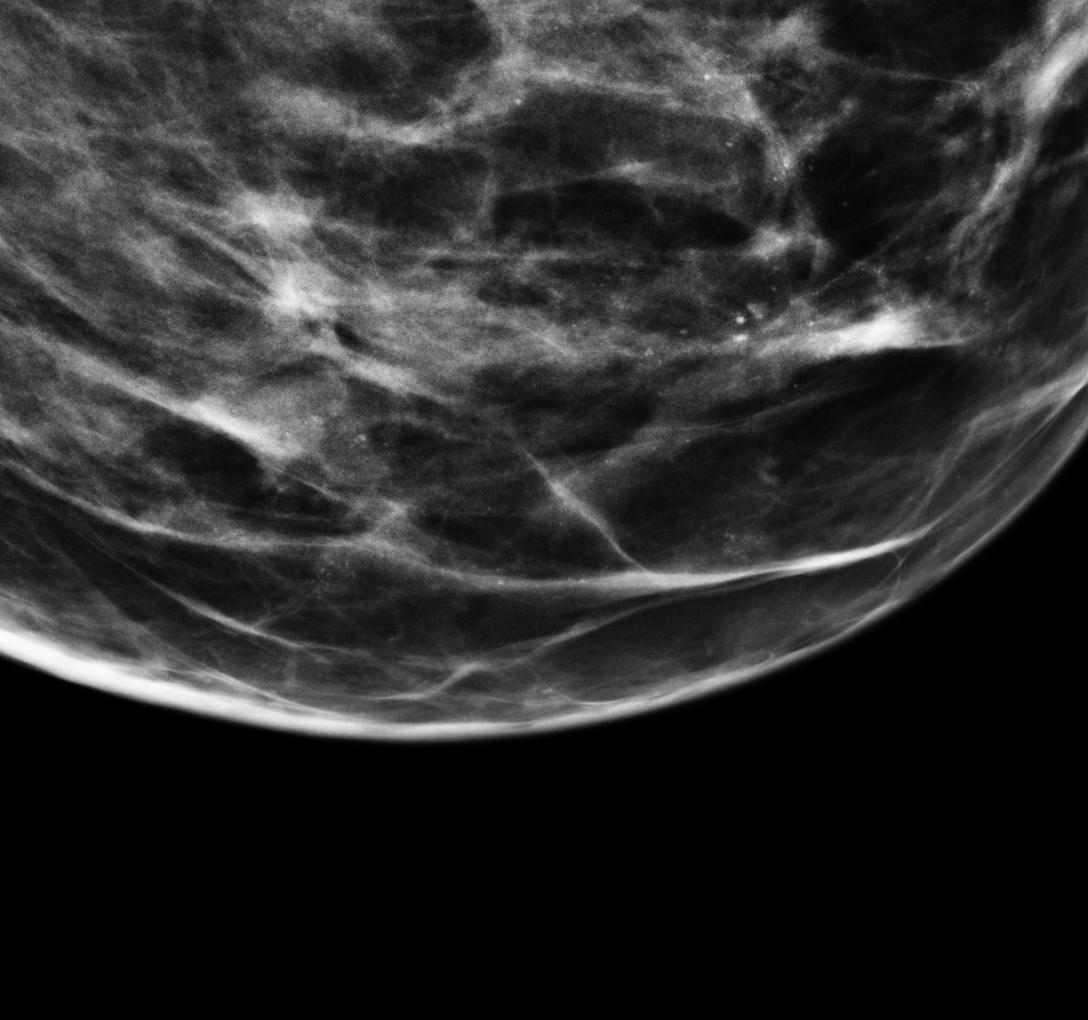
This image is cropped from a mammogram.
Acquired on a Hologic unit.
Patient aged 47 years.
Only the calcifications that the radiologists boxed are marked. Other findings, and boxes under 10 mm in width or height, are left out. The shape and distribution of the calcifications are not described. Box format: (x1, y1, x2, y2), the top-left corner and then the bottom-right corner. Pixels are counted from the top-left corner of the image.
In the image, one box marks calcifications, at (459, 206, 870, 403).